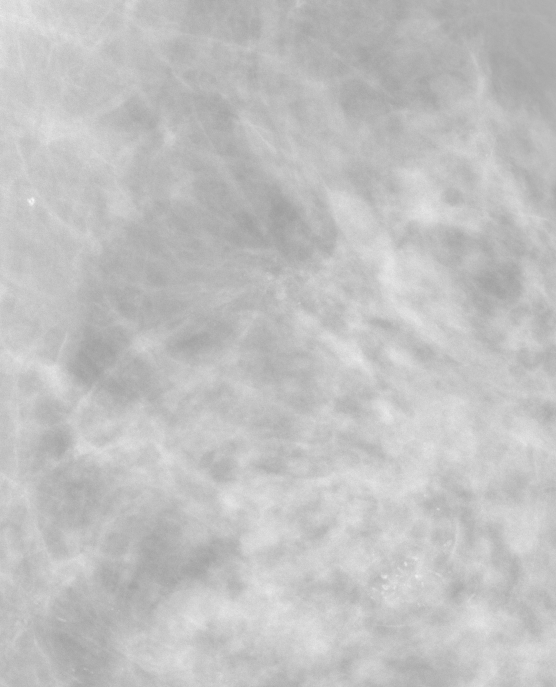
Cropped detail of a digital mammogram.
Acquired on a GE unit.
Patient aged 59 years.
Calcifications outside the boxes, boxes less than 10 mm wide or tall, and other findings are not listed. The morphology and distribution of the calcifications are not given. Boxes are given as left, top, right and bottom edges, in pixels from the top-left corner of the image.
Marked: microcalcifications, at {"left": 360, "top": 529, "right": 467, "bottom": 641}.